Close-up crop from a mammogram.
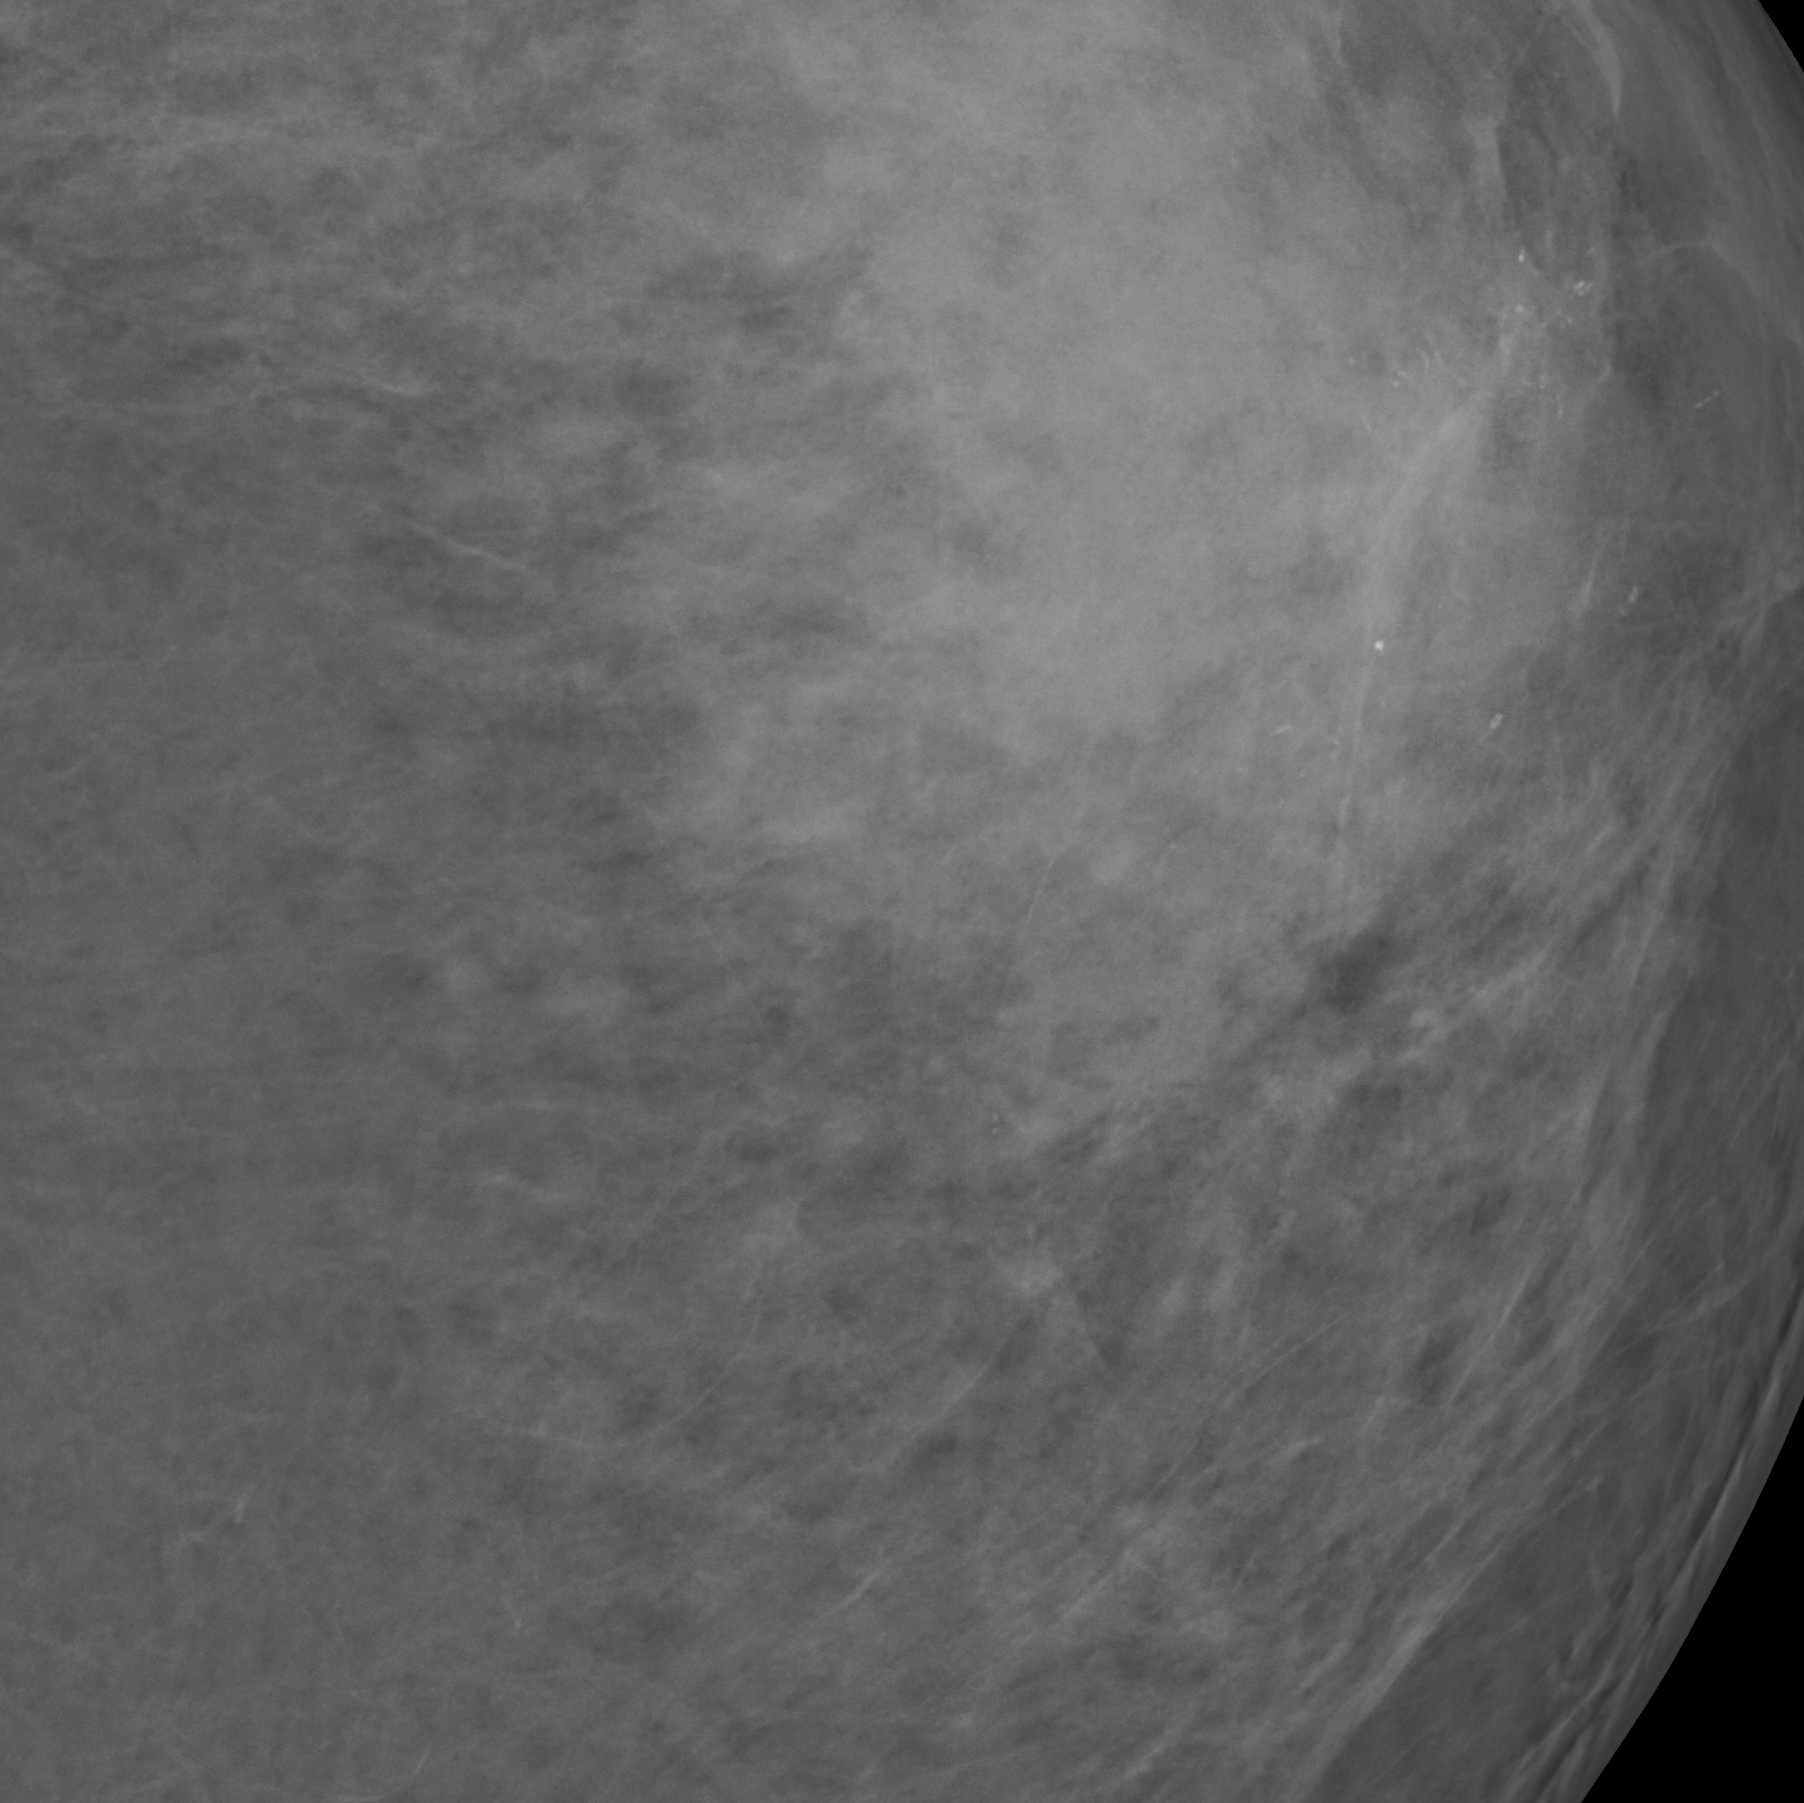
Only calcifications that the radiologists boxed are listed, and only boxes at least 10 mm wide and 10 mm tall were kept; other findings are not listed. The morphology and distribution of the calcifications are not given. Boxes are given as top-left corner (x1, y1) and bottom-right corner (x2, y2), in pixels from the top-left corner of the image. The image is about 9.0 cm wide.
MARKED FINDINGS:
In the image, one box marks calcifications, at {"x1": 1289, "y1": 190, "x2": 1743, "y2": 814}.
Size of the box: about 23 x 31 mm (width x height).